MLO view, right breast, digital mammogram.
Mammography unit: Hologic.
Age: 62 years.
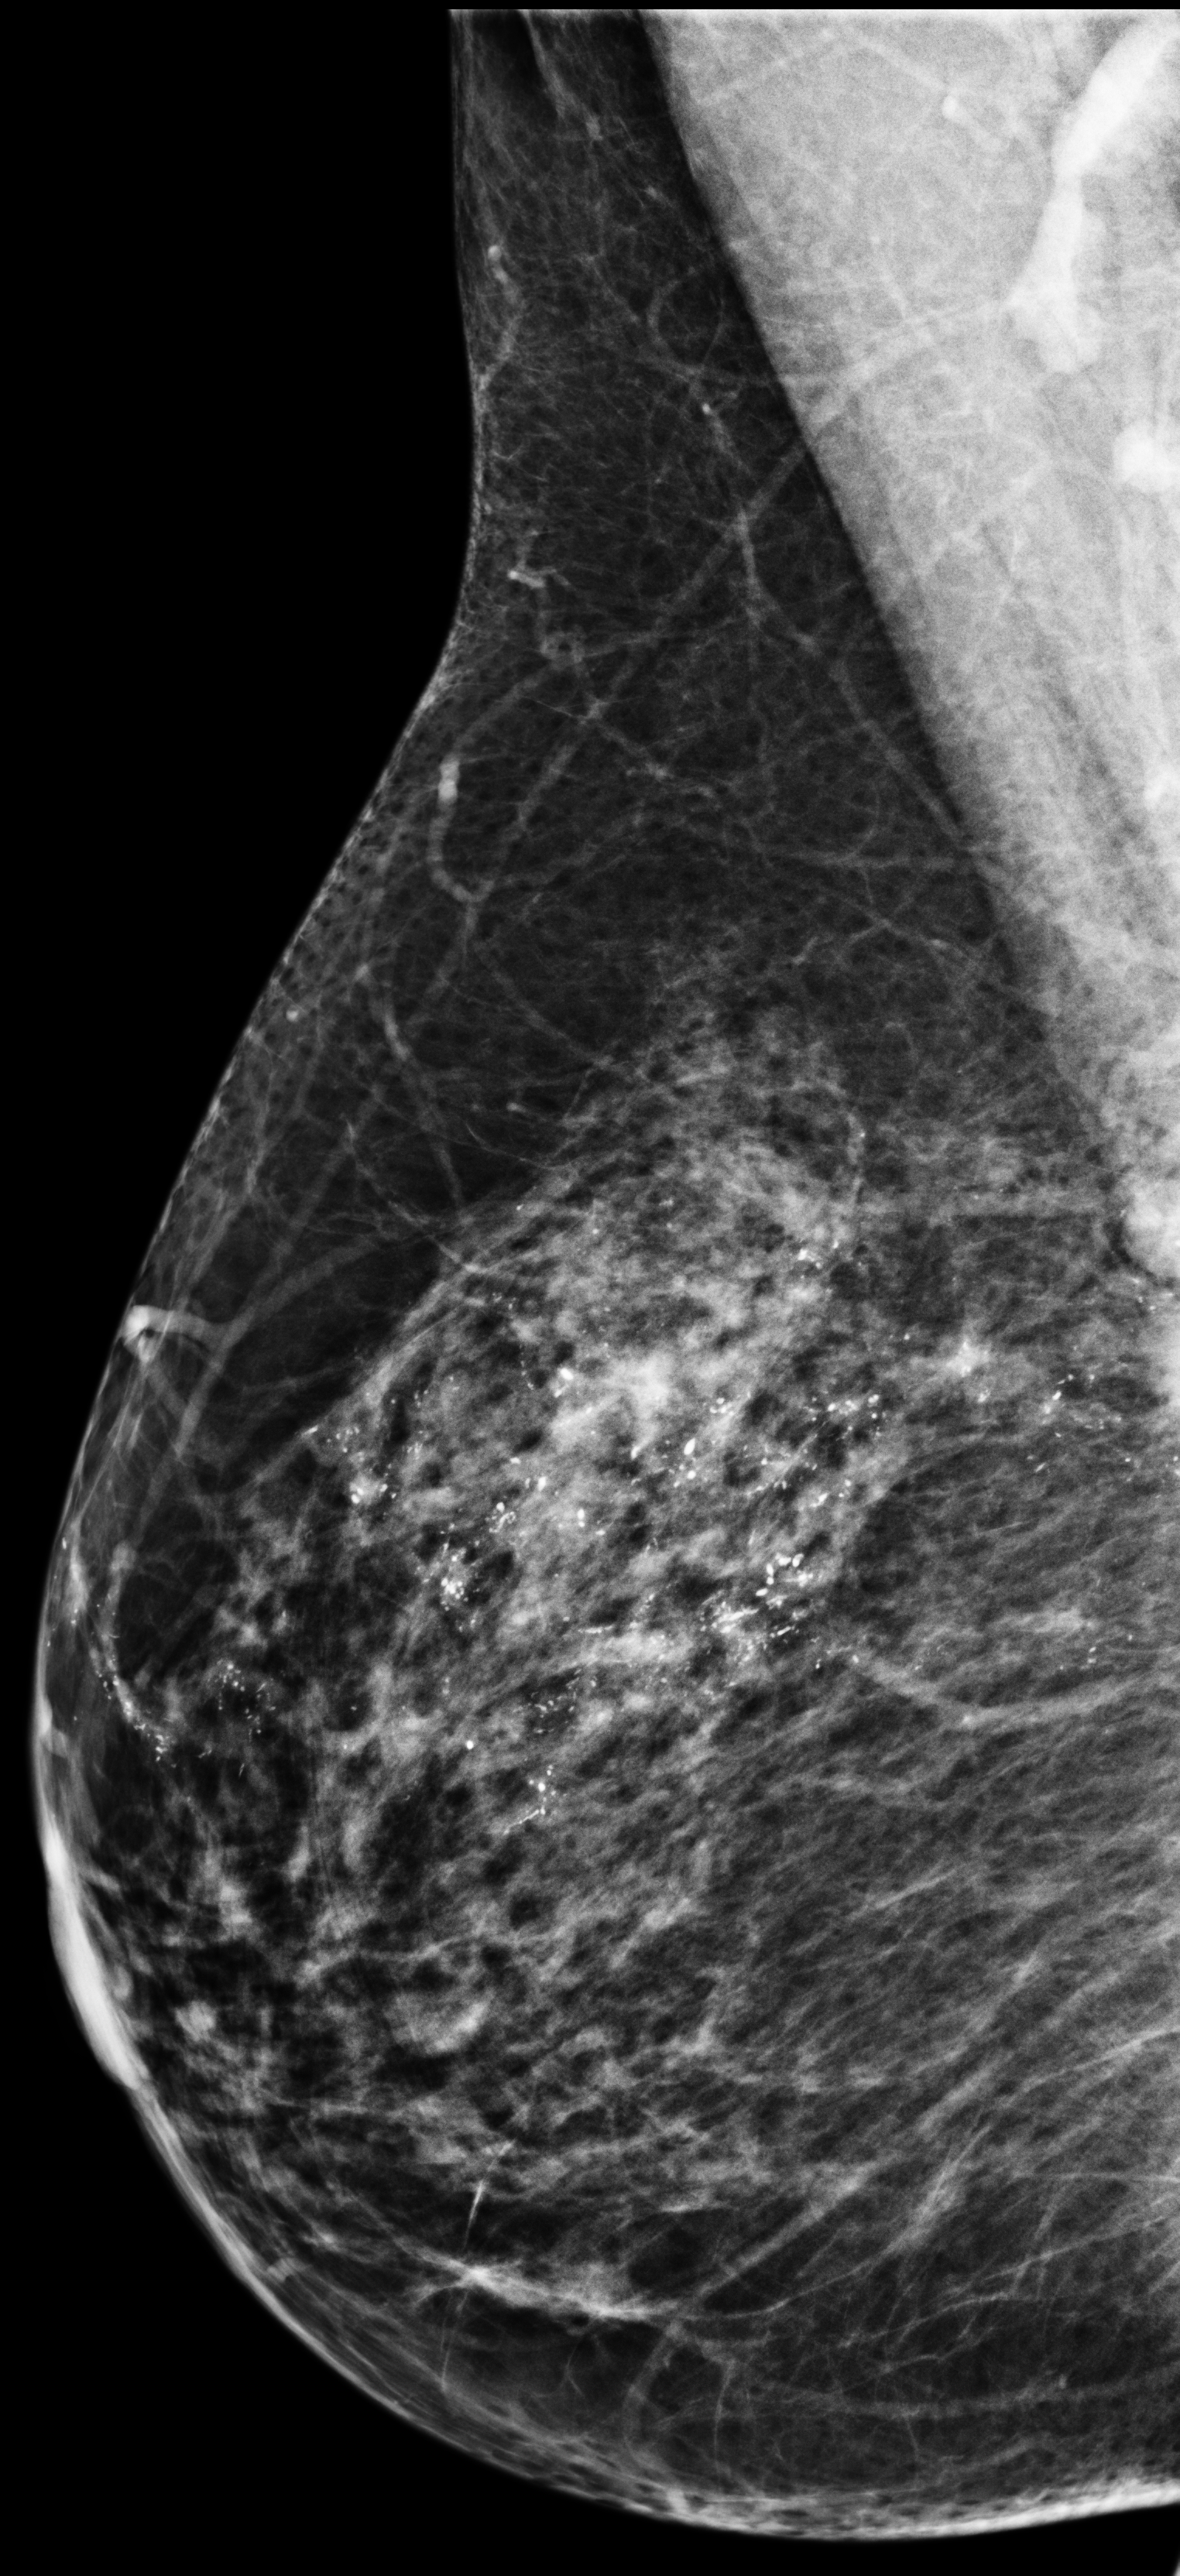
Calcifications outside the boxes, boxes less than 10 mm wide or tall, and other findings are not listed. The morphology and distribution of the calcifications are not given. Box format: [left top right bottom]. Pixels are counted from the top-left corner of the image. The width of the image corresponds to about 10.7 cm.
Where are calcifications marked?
In the image, one box marks calcifications, at [43 867 1148 2146].
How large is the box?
The box measures about 100 x 116 mm (width x height).